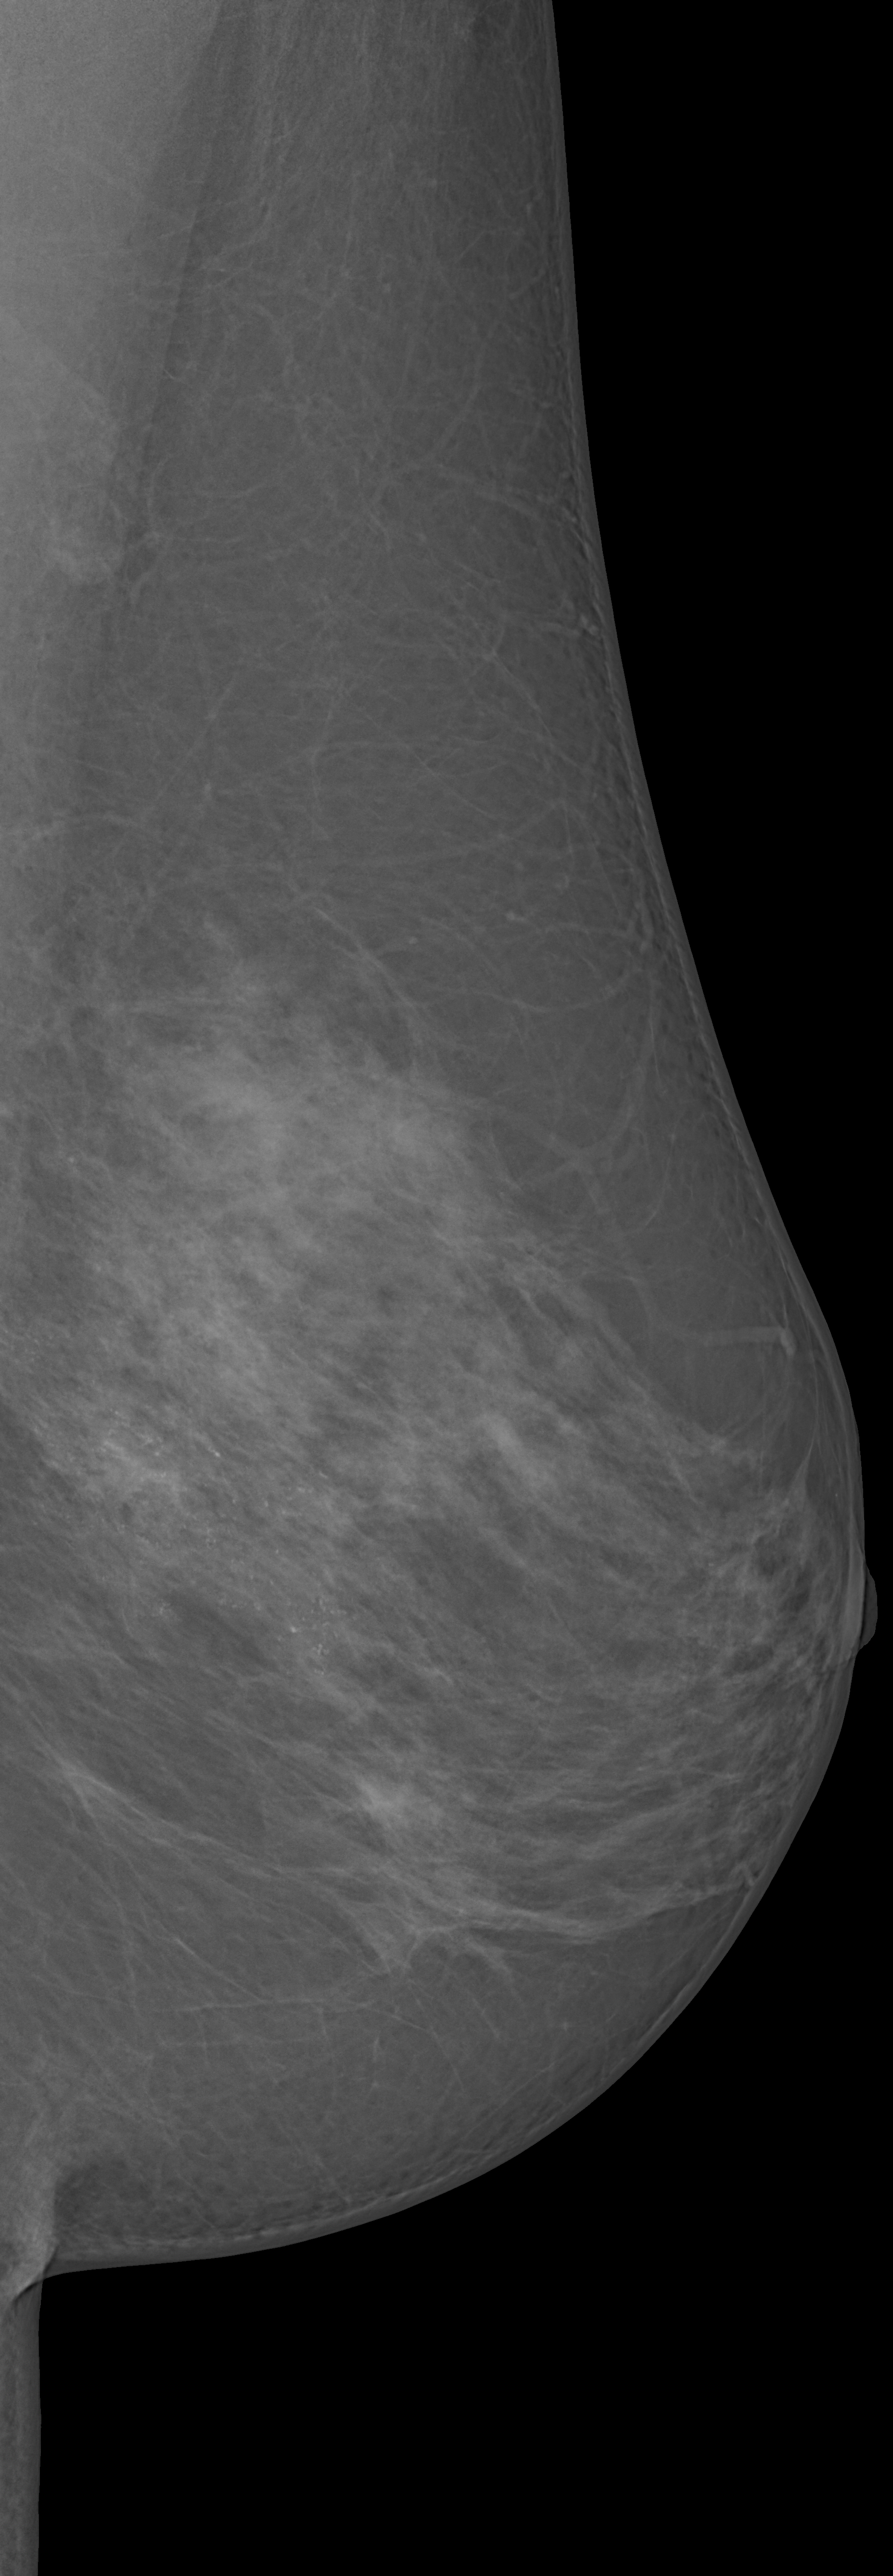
This is the MLO view of the left breast.
Acquired on a Philips unit.
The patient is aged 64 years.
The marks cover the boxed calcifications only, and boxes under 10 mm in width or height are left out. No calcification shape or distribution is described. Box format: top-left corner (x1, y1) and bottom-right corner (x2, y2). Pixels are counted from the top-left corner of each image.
The radiologists marked calcifications in image 1: {"x1": 9, "y1": 1301, "x2": 361, "y2": 1693}.
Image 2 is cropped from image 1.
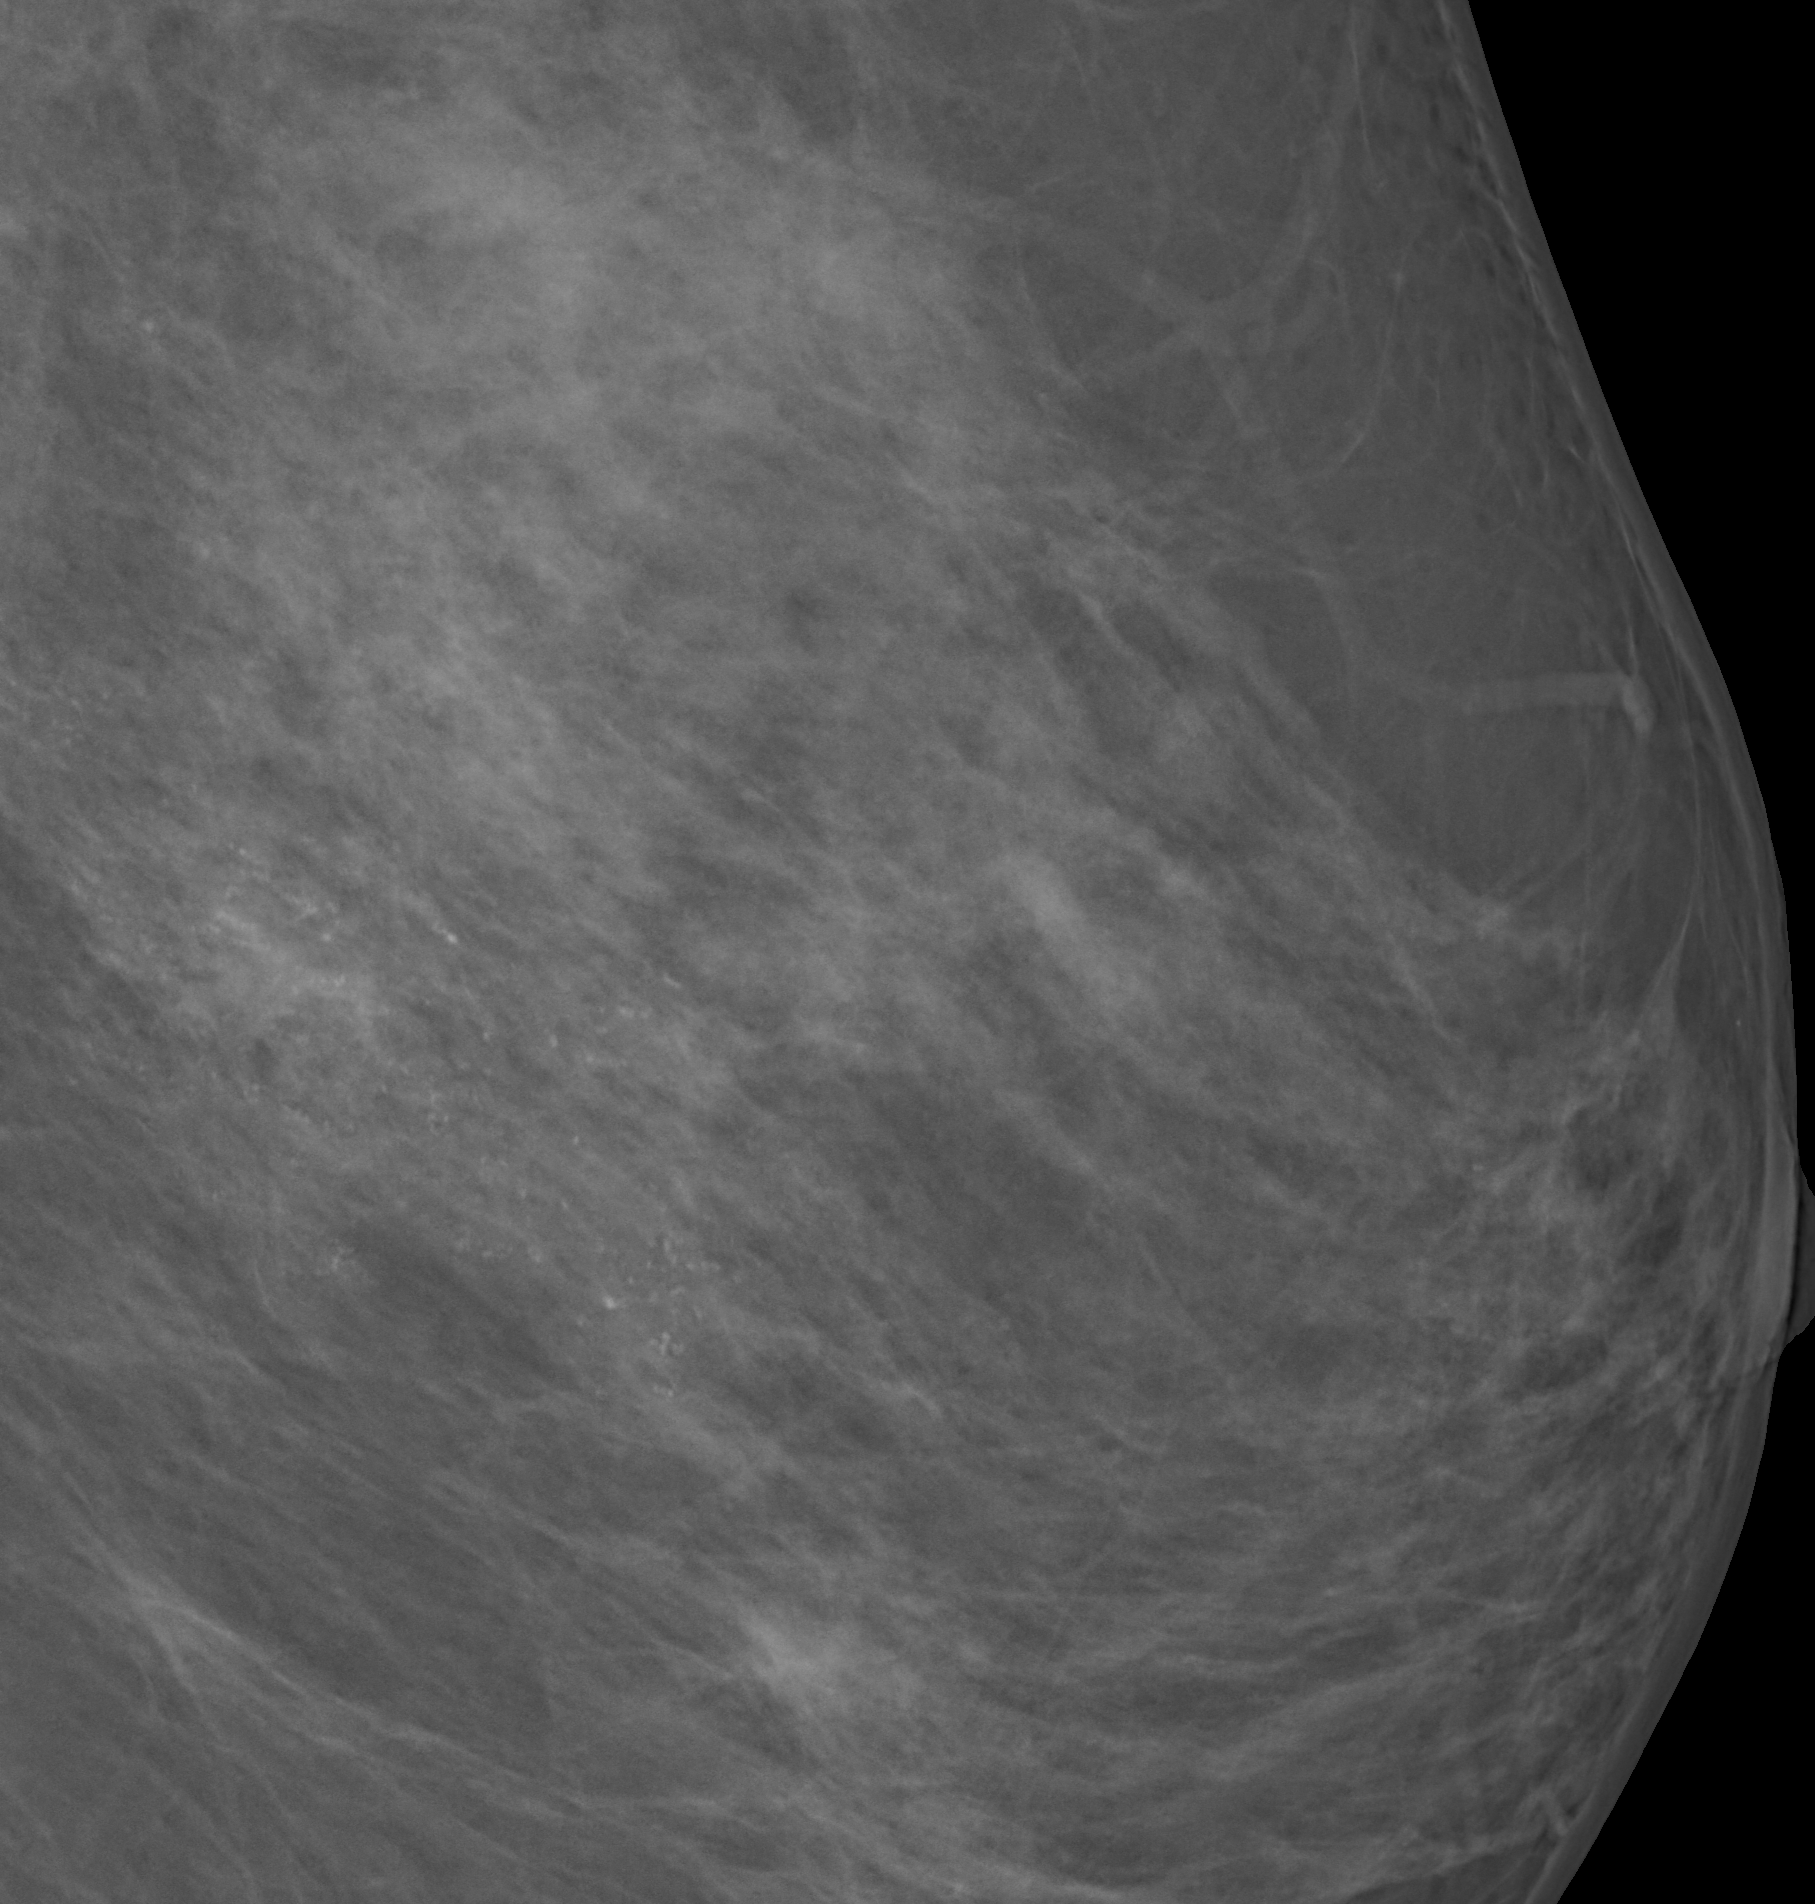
The marked calcifications lie within {"x1": 19, "y1": 620, "x2": 751, "y2": 1434} in image 2.